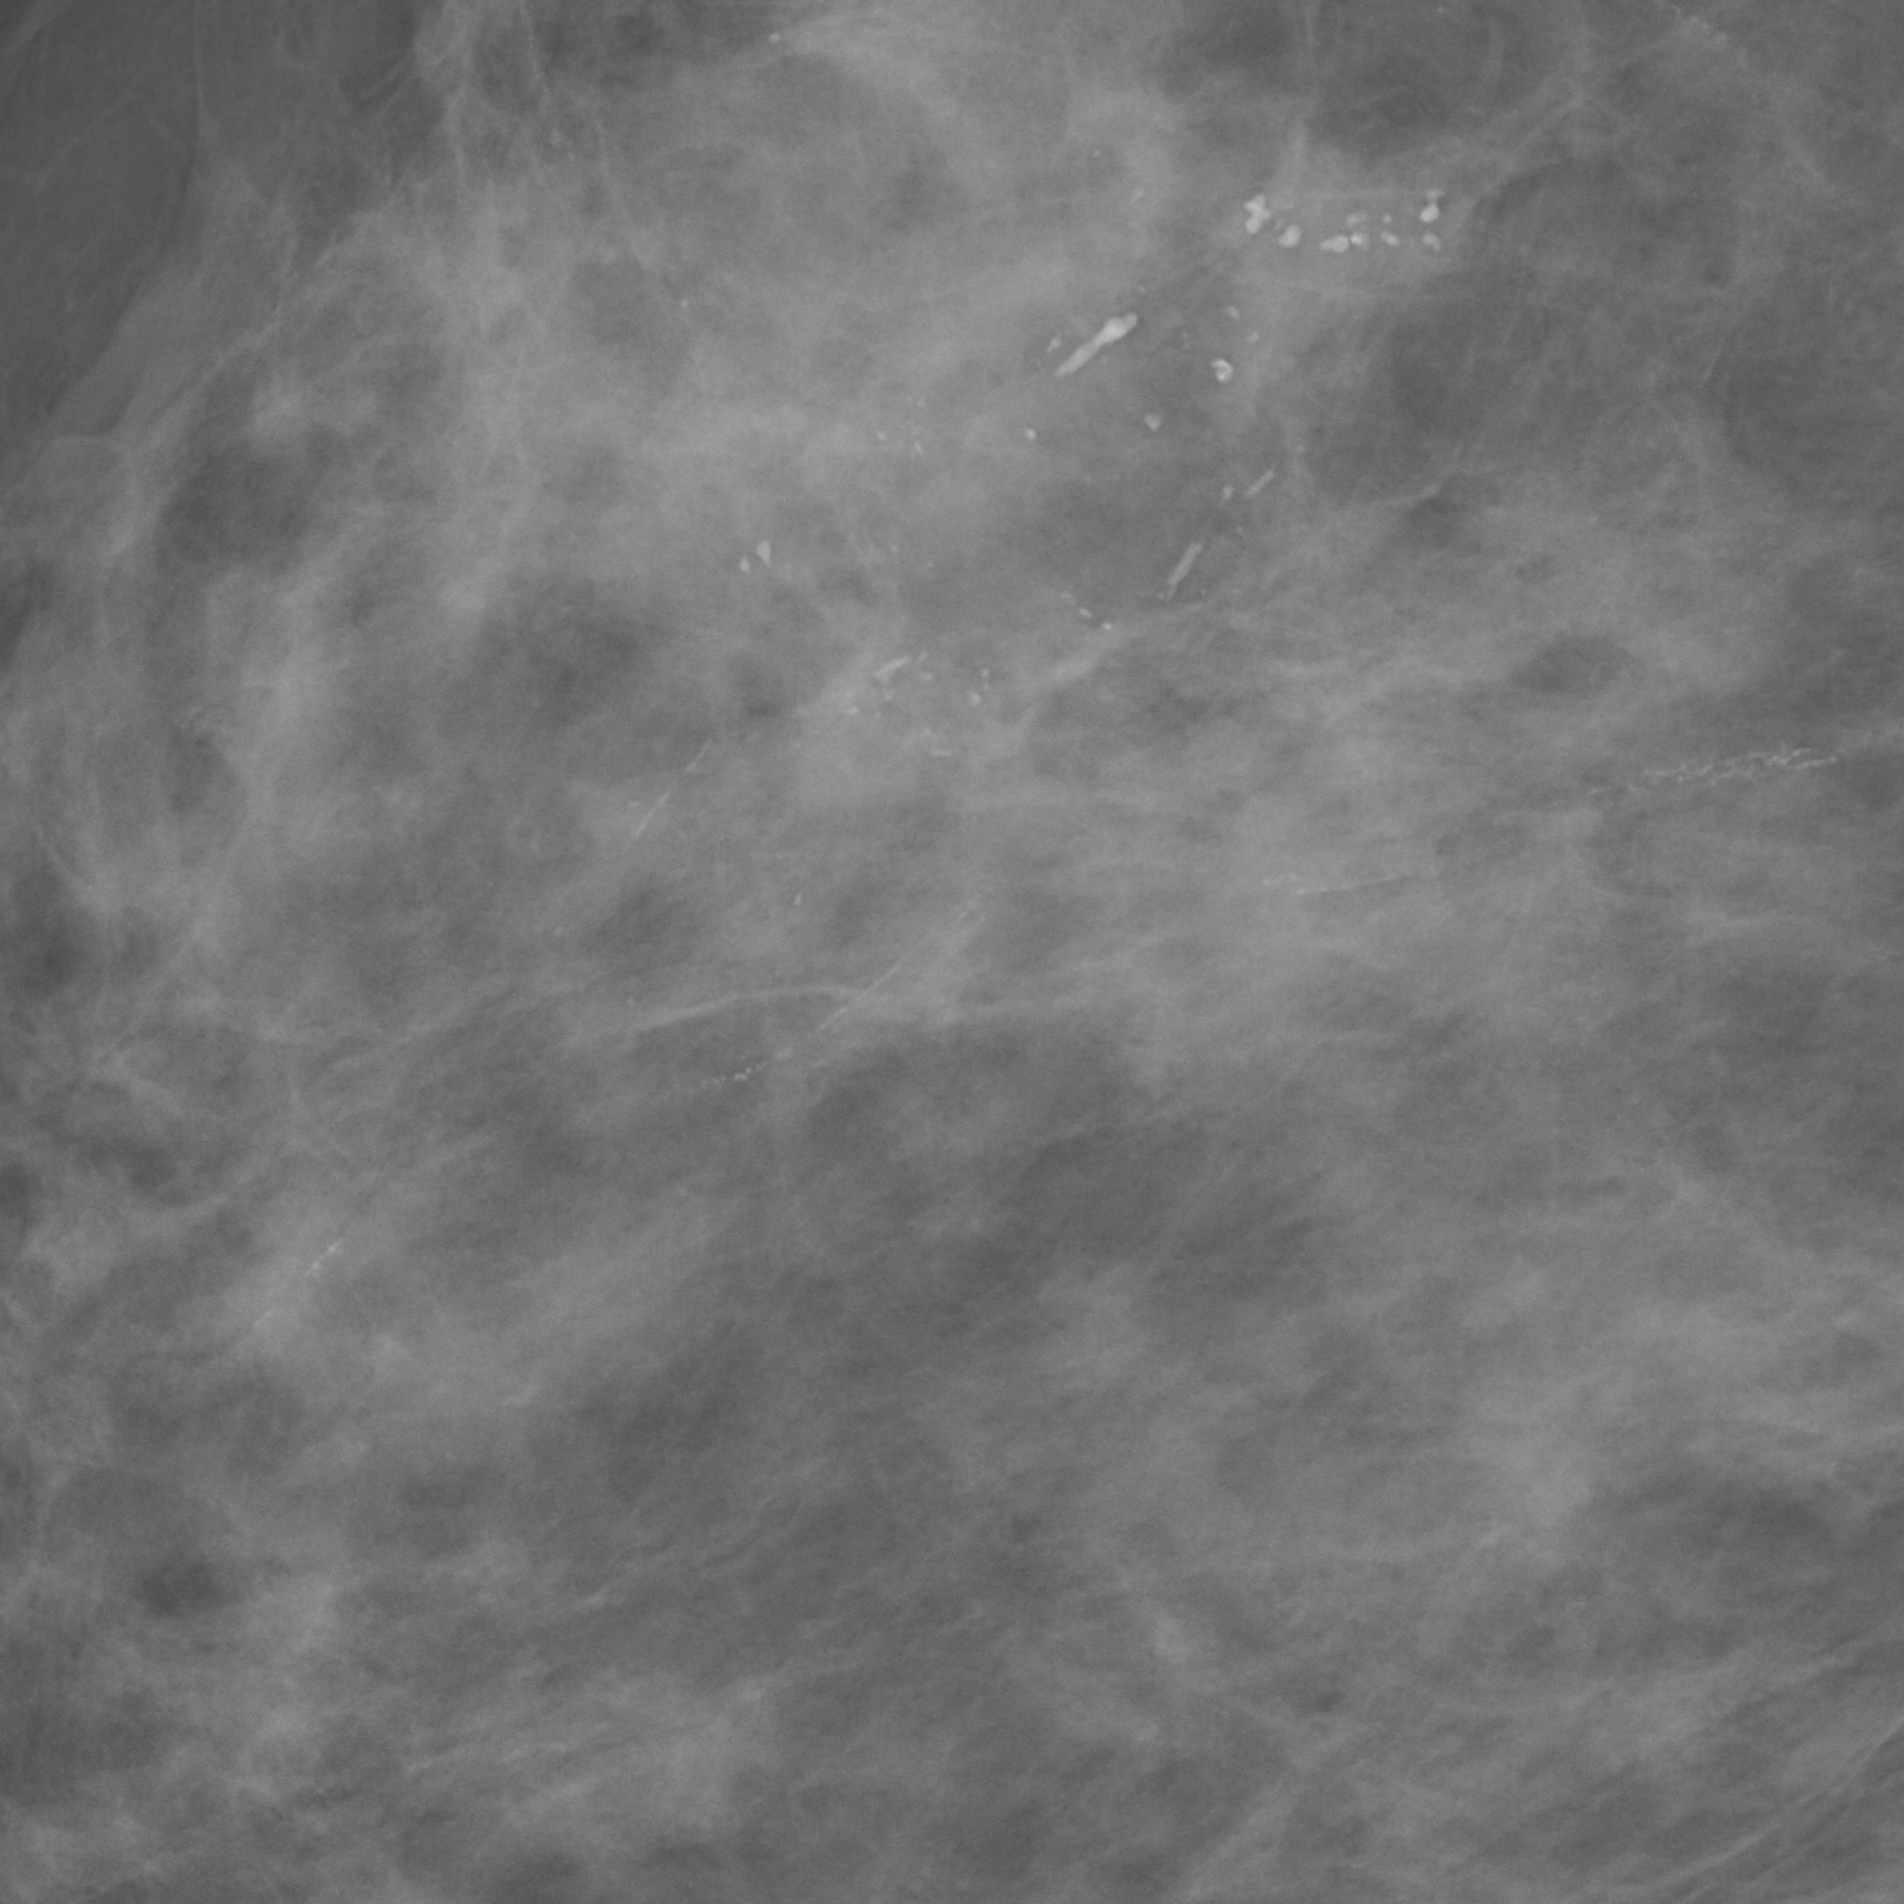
Close-up crop from a mammogram.
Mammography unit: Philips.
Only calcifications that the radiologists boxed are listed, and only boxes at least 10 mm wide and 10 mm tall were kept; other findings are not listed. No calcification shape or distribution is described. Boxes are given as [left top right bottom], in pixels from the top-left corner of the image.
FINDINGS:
In the image, one box marks microcalcifications, at [541 159 1468 860].